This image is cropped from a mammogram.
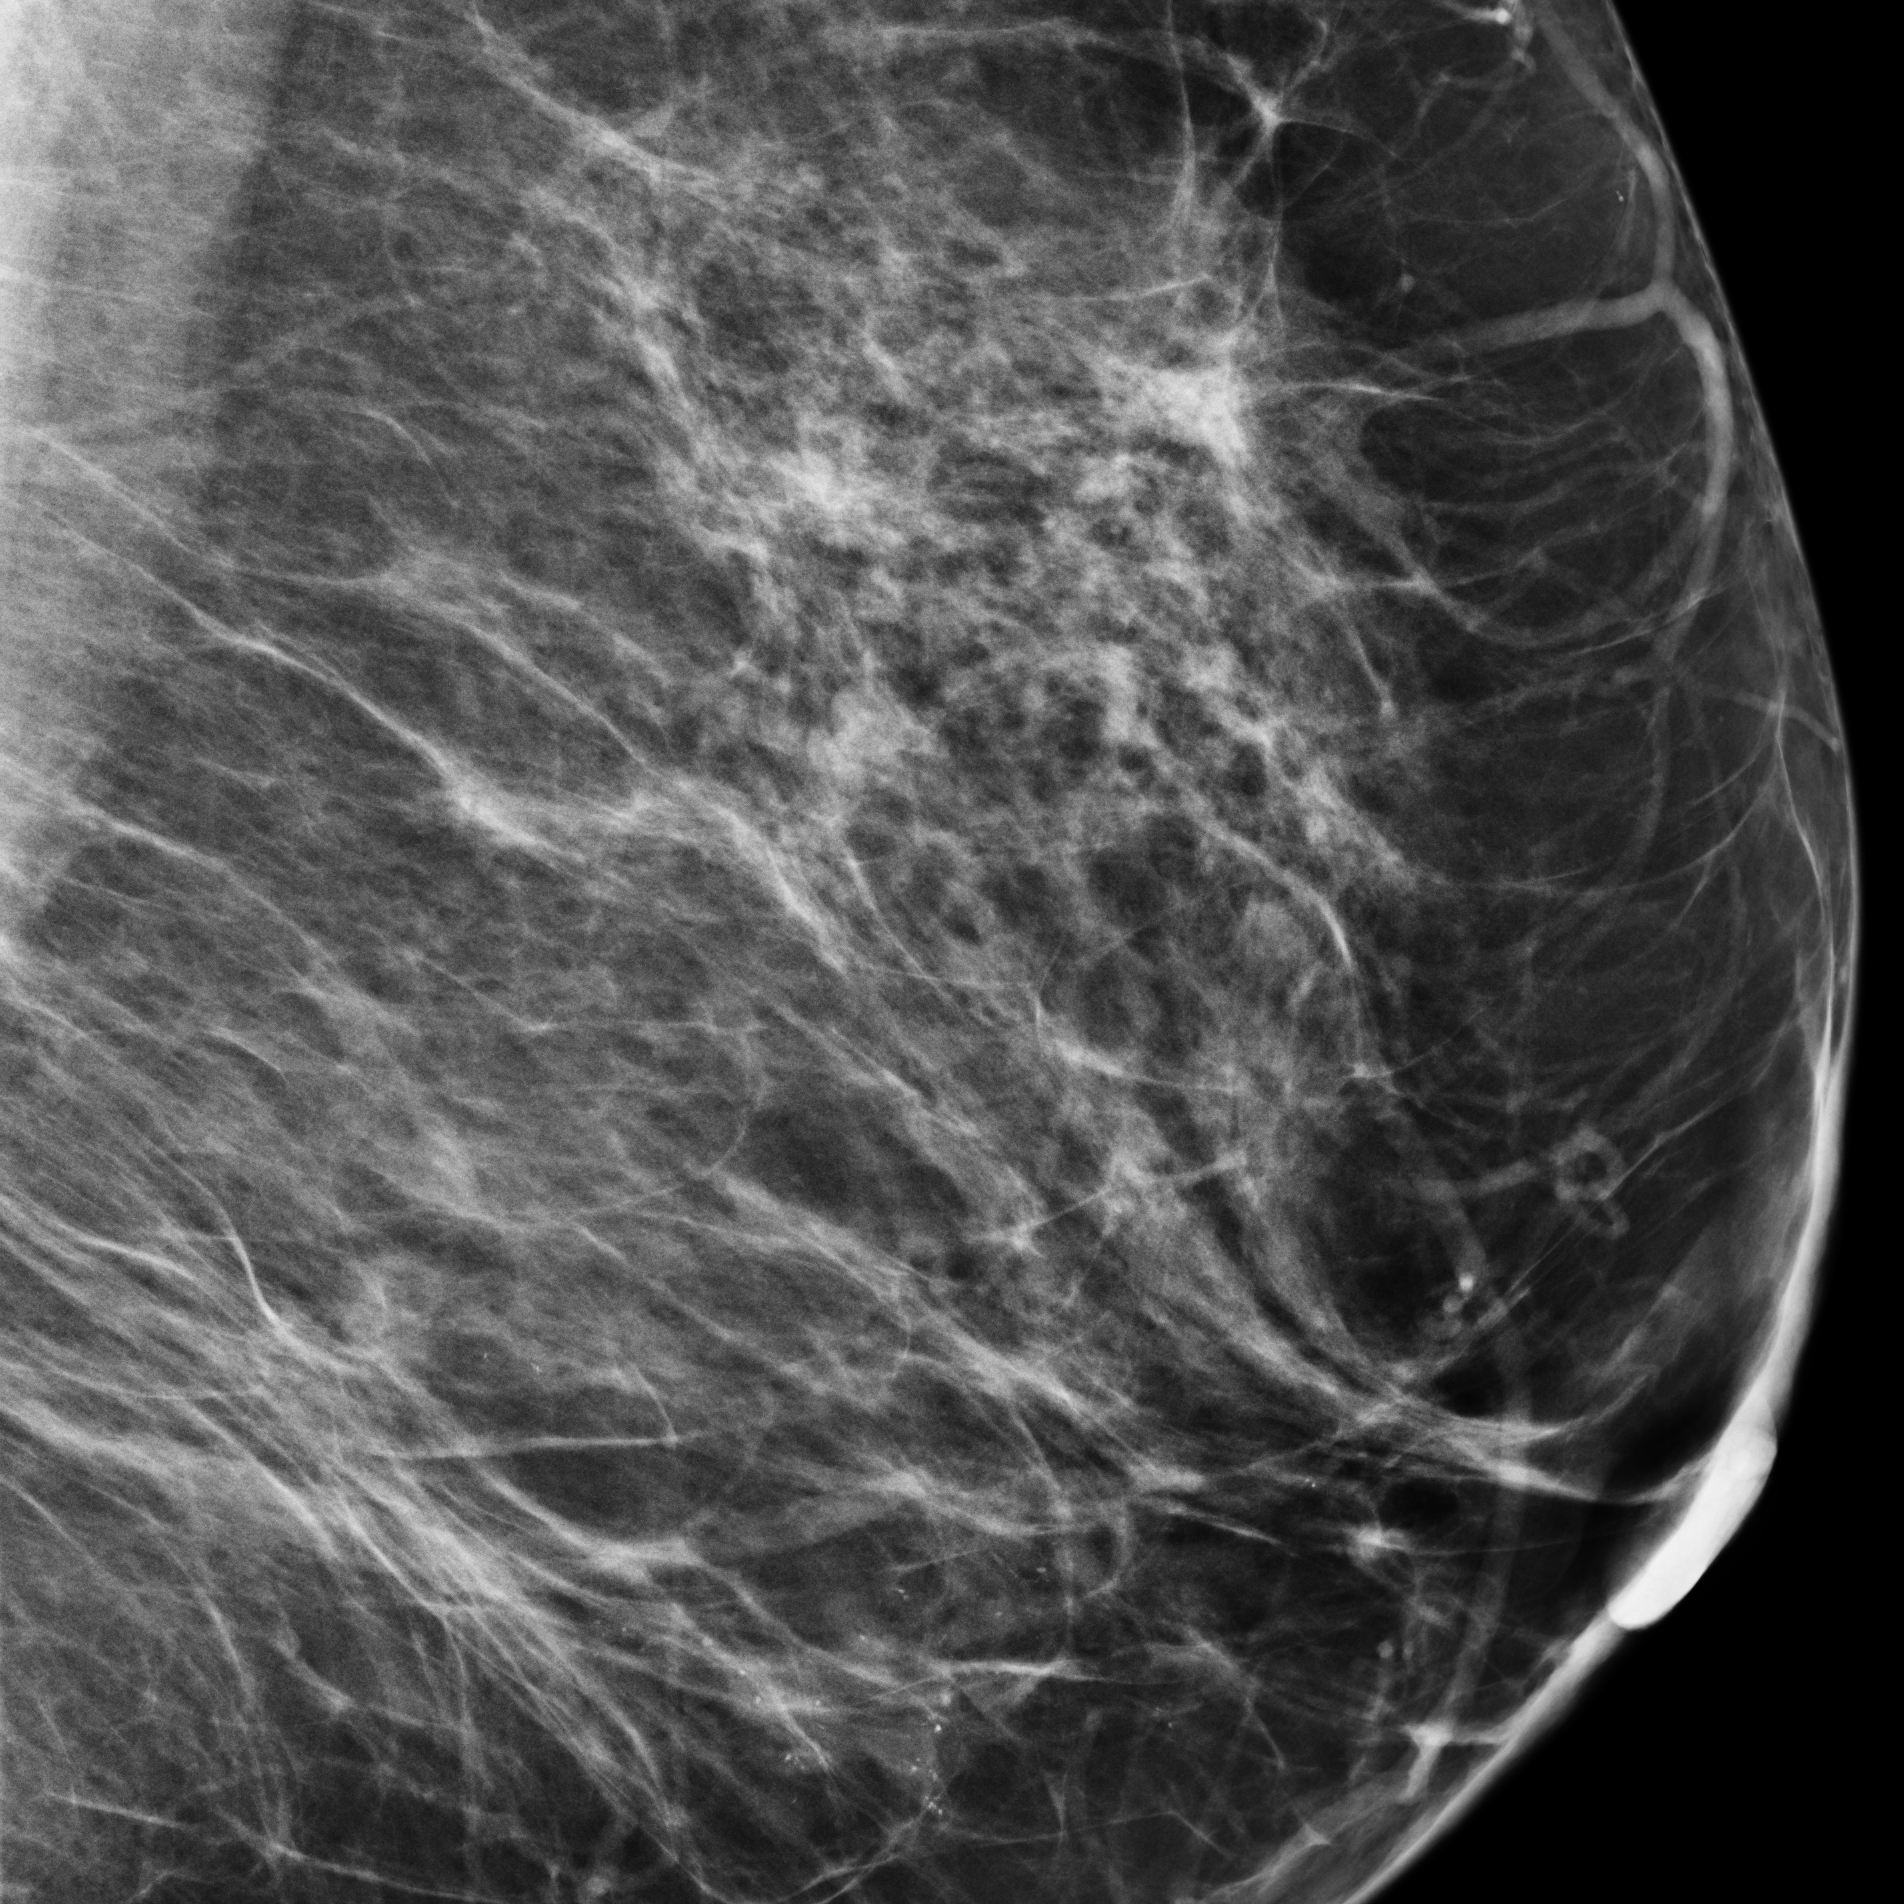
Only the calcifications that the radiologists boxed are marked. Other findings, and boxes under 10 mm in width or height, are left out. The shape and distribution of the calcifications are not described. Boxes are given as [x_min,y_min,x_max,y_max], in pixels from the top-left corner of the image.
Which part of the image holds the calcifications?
Marked: calcifications, at [576,1533,1260,1860].